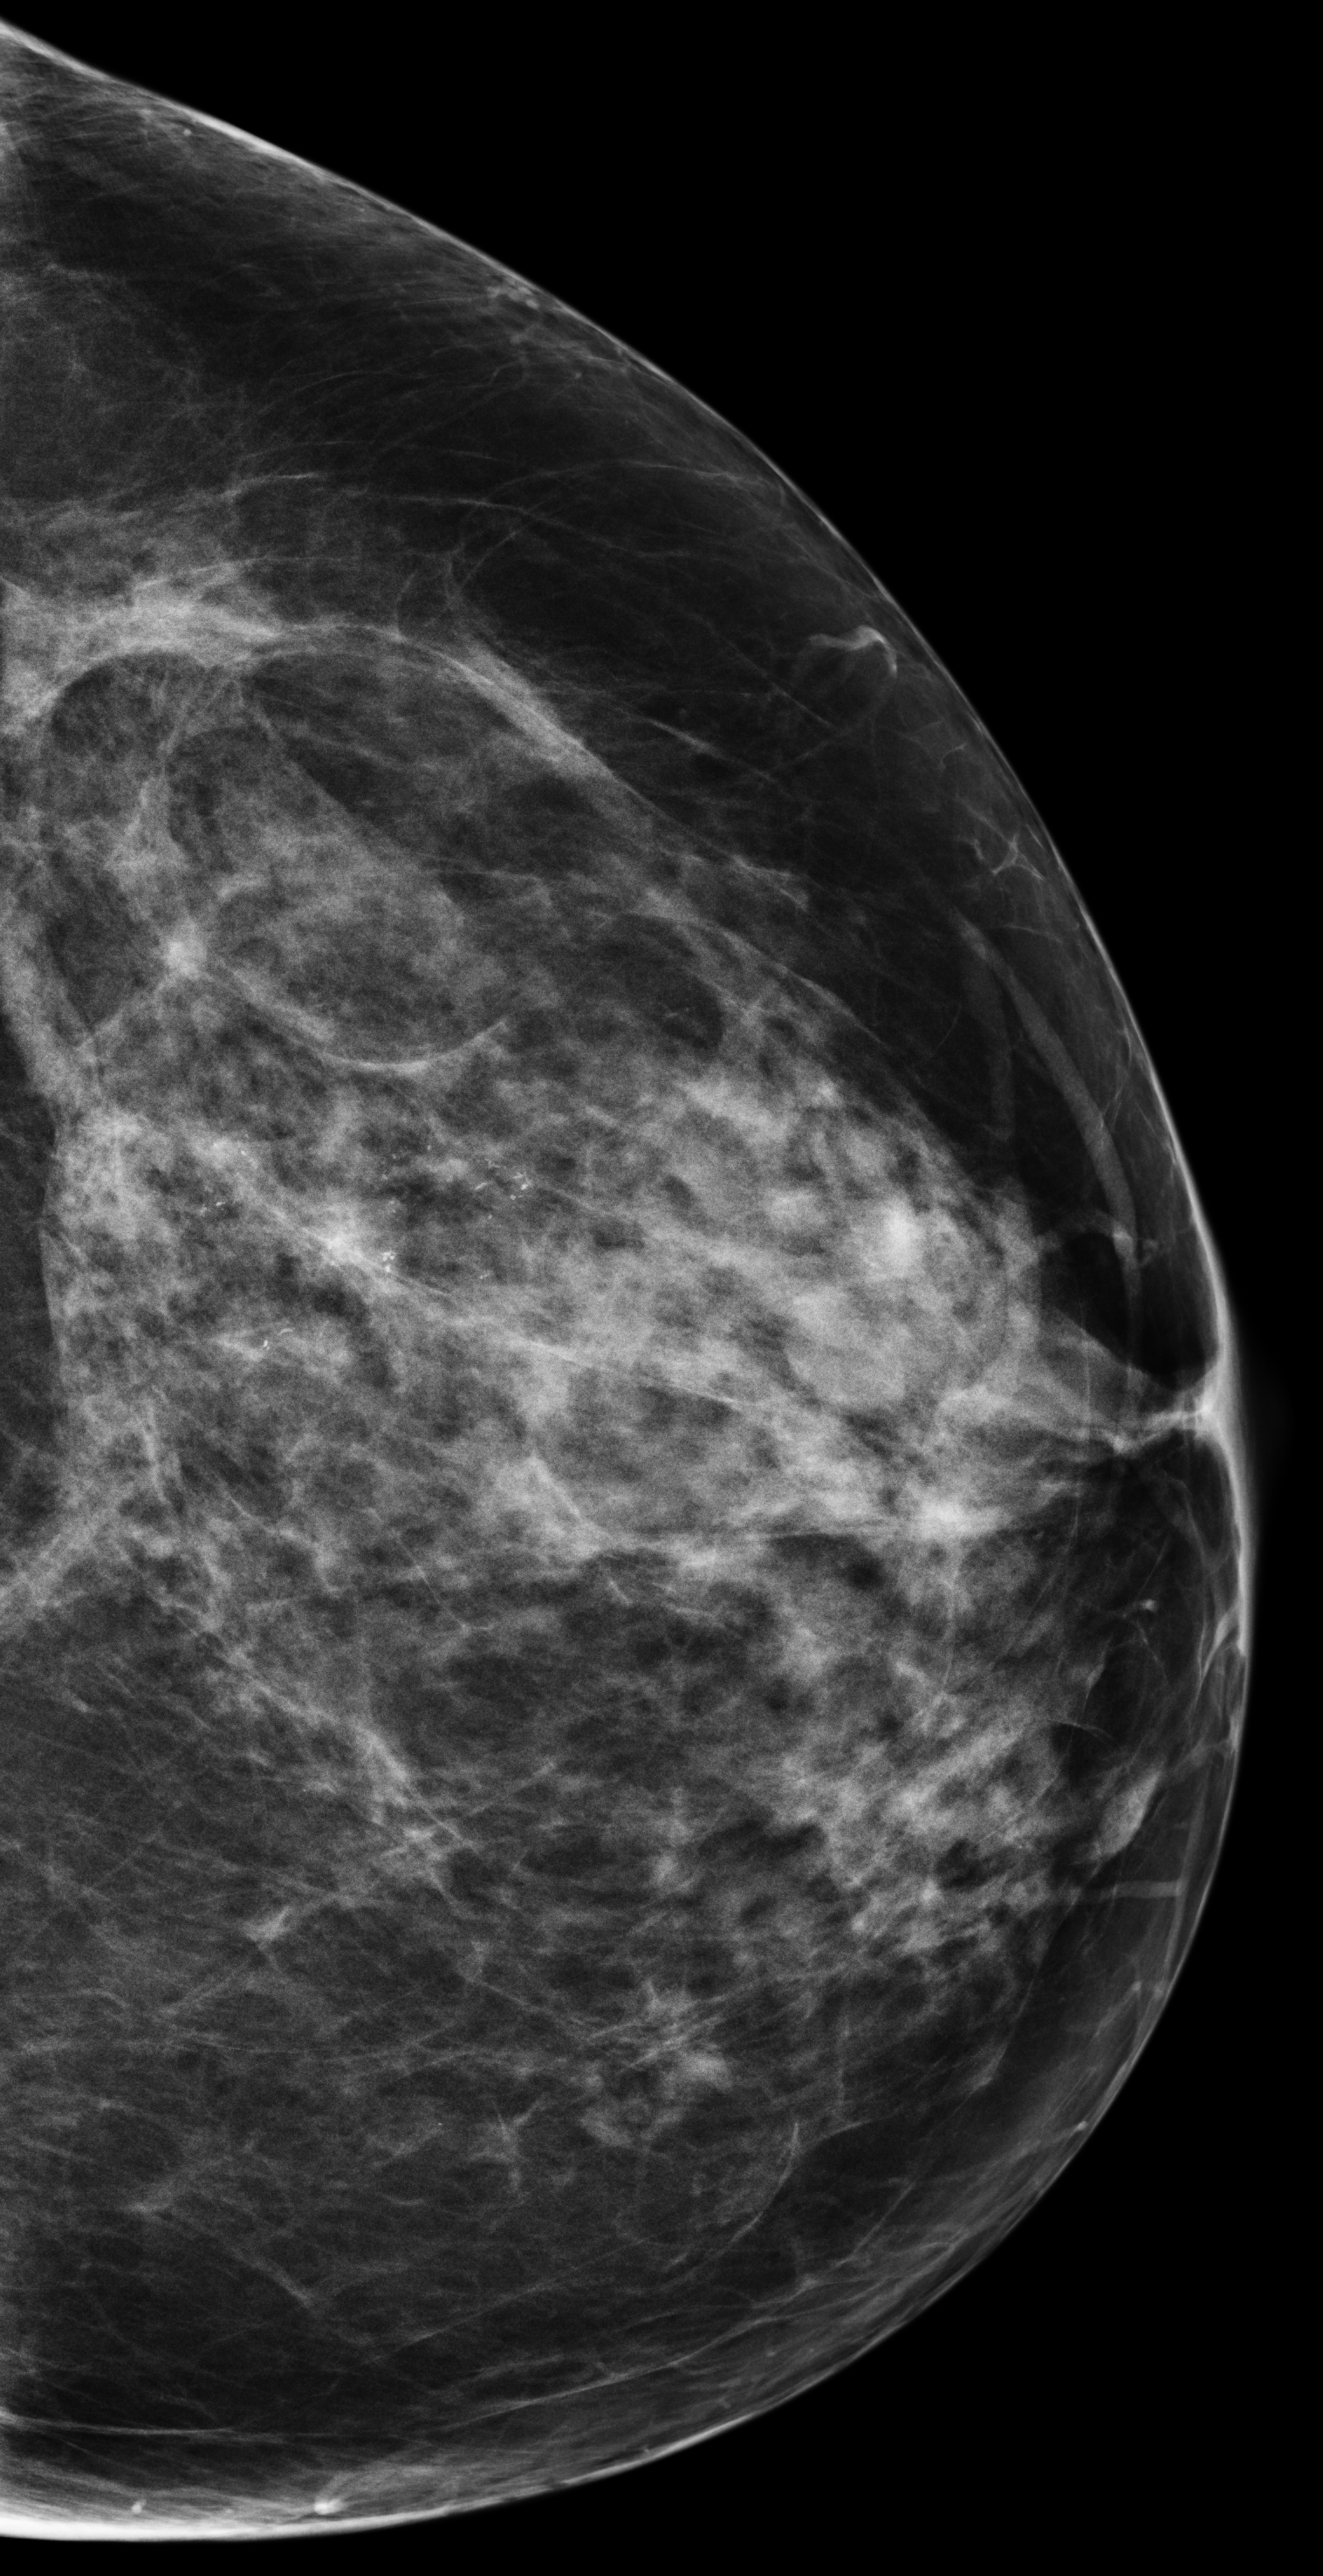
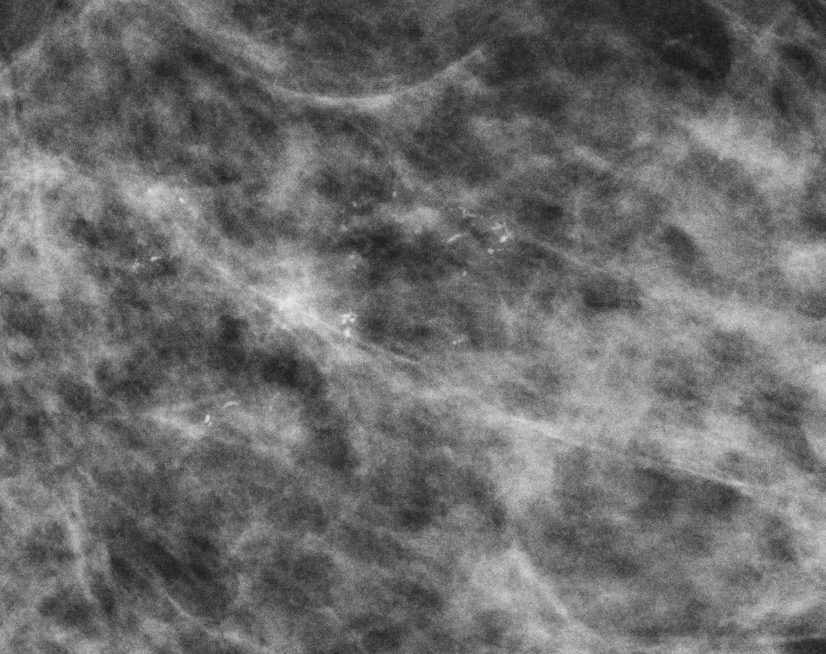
Mammogram of the left breast, craniocaudal (CC) view.
Mammography unit: Hologic.
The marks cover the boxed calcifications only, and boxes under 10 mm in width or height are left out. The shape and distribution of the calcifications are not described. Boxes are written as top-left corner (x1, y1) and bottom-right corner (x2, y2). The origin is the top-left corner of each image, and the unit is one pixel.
Marked in image 1: calcifications, at (x1=170, y1=1109, x2=552, y2=1350).
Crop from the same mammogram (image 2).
In image 2, one box marks calcifications, at (x1=98, y1=150, x2=536, y2=426).